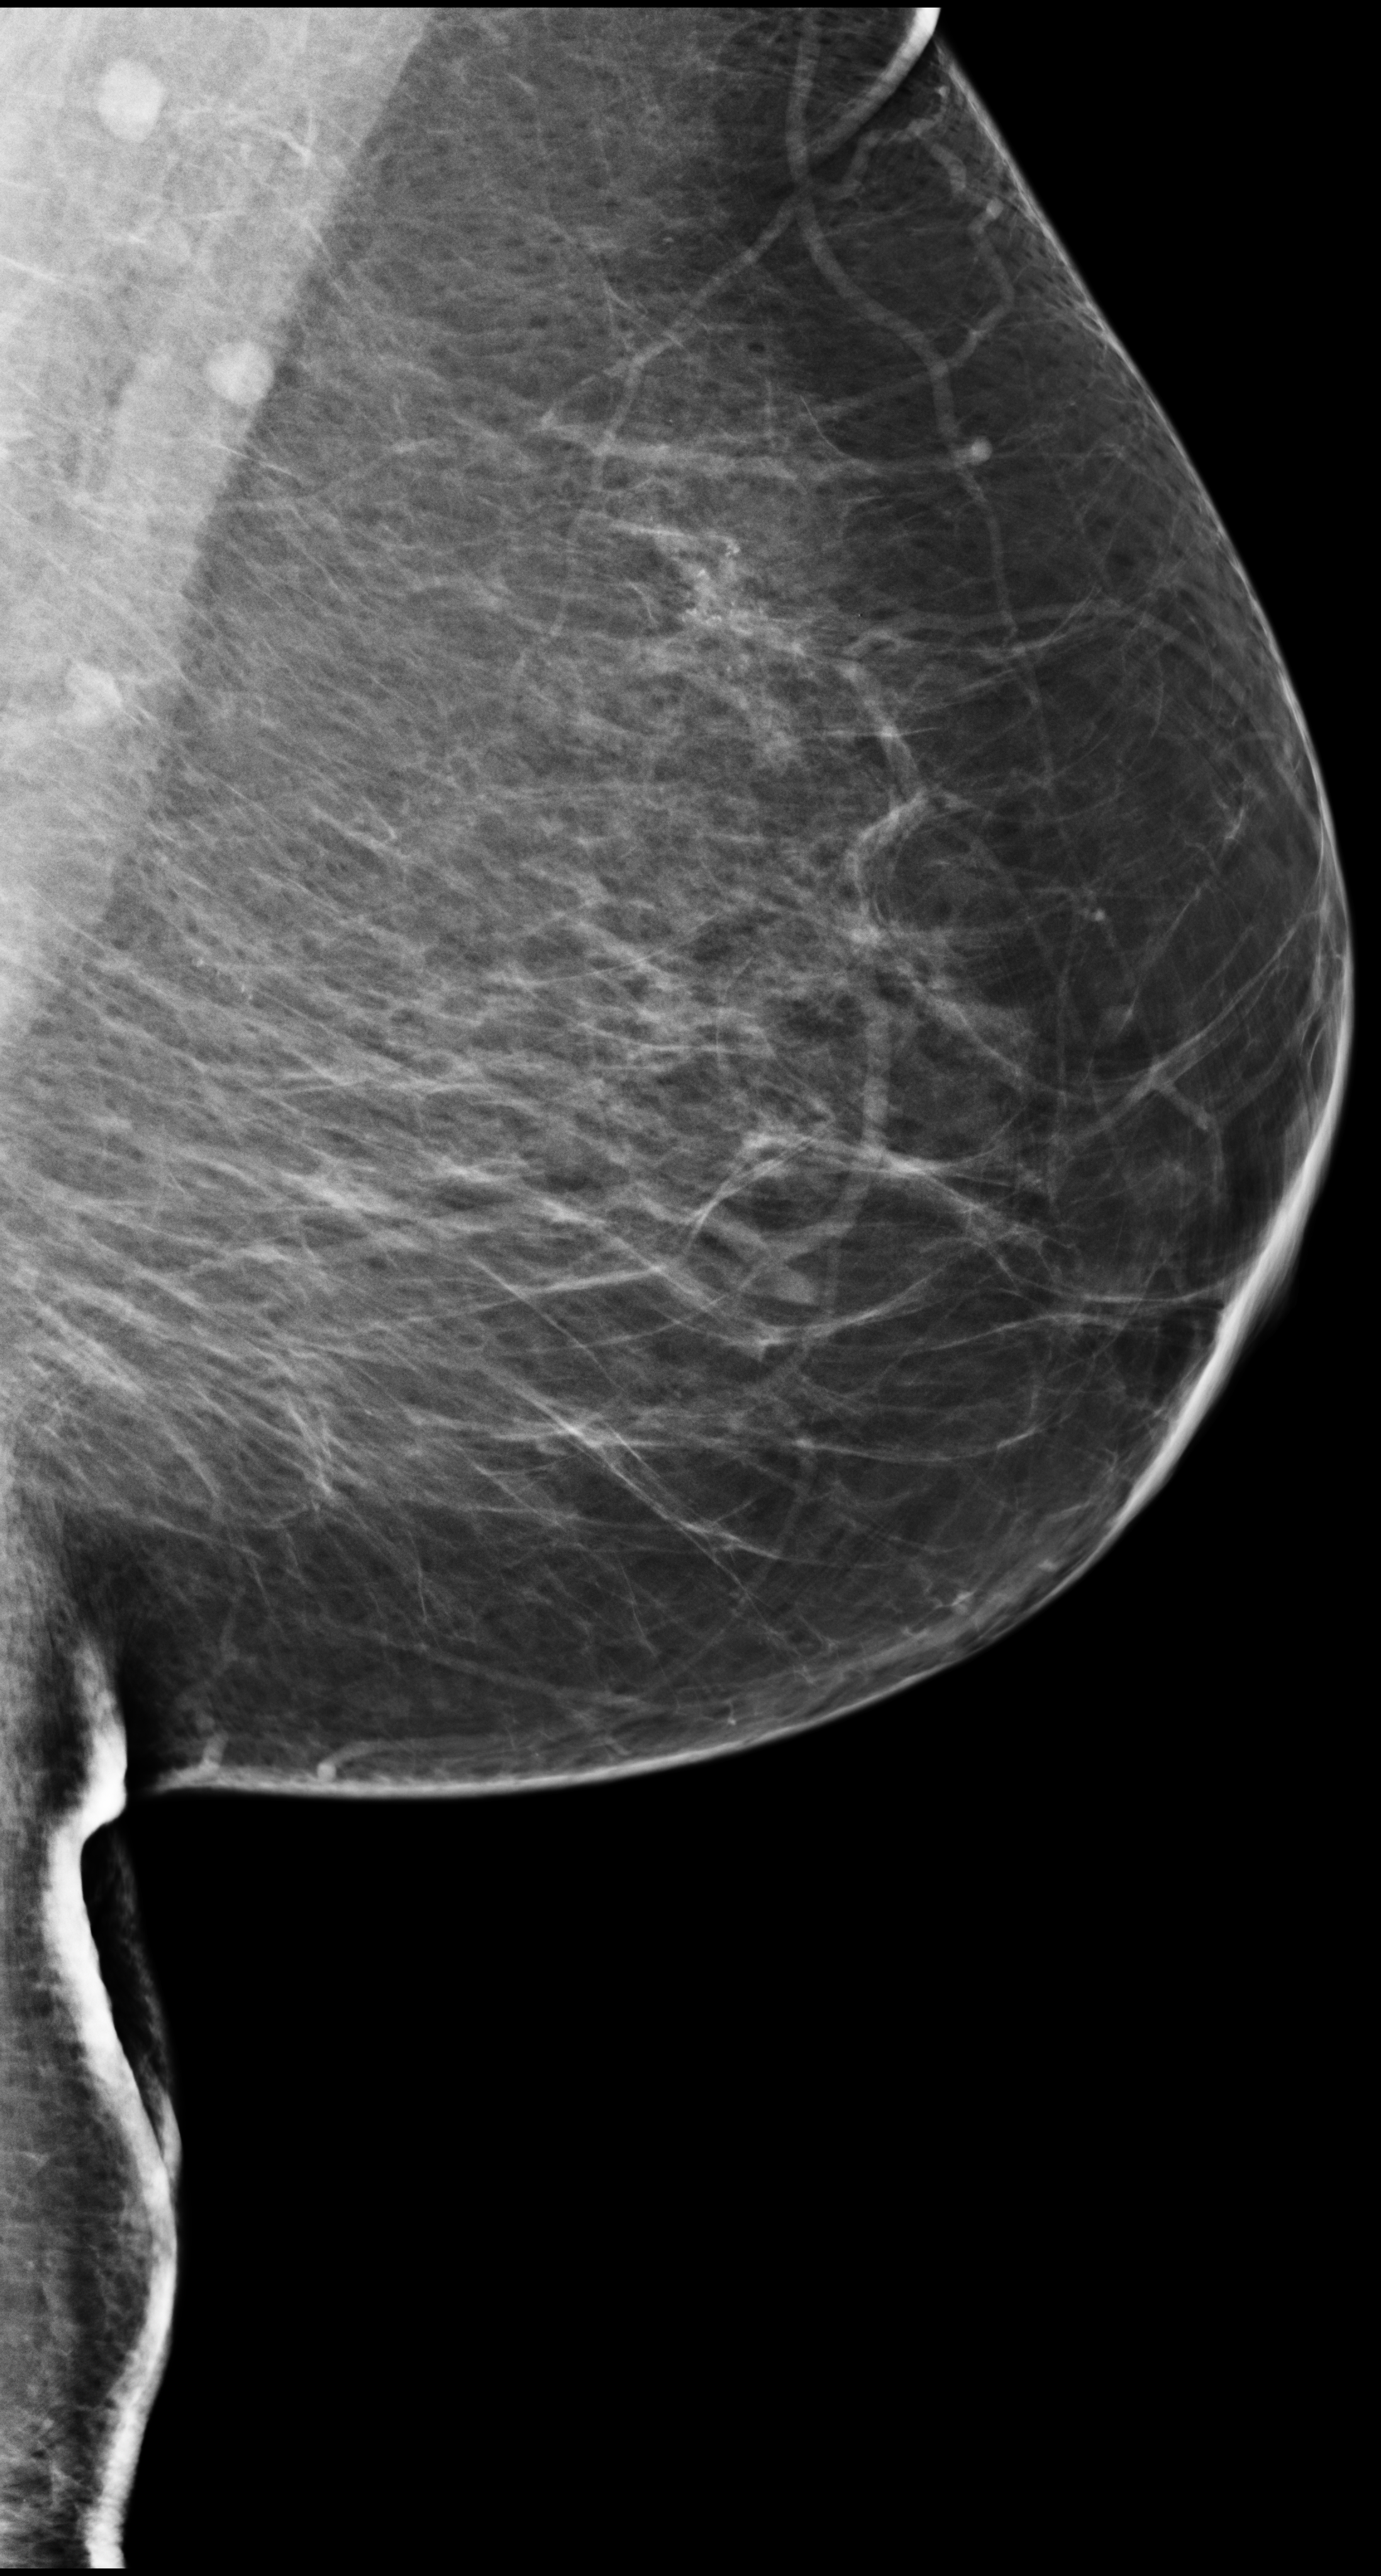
Left MLO mammogram.
The image comes from a Hologic system.
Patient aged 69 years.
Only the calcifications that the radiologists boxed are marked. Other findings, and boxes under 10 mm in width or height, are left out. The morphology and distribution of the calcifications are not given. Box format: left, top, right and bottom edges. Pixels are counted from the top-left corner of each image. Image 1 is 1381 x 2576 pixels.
Marked in image 1: microcalcifications, at {"left": 655, "top": 541, "right": 791, "bottom": 677}.
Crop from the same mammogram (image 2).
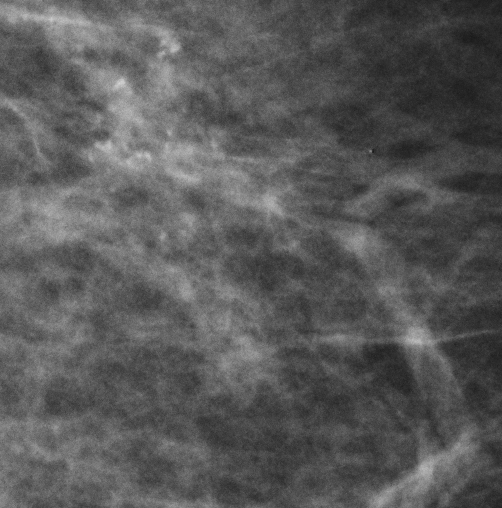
Within this crop (image 2) the box around the marked calcifications lies at {"left": 45, "top": 33, "right": 262, "bottom": 250}.